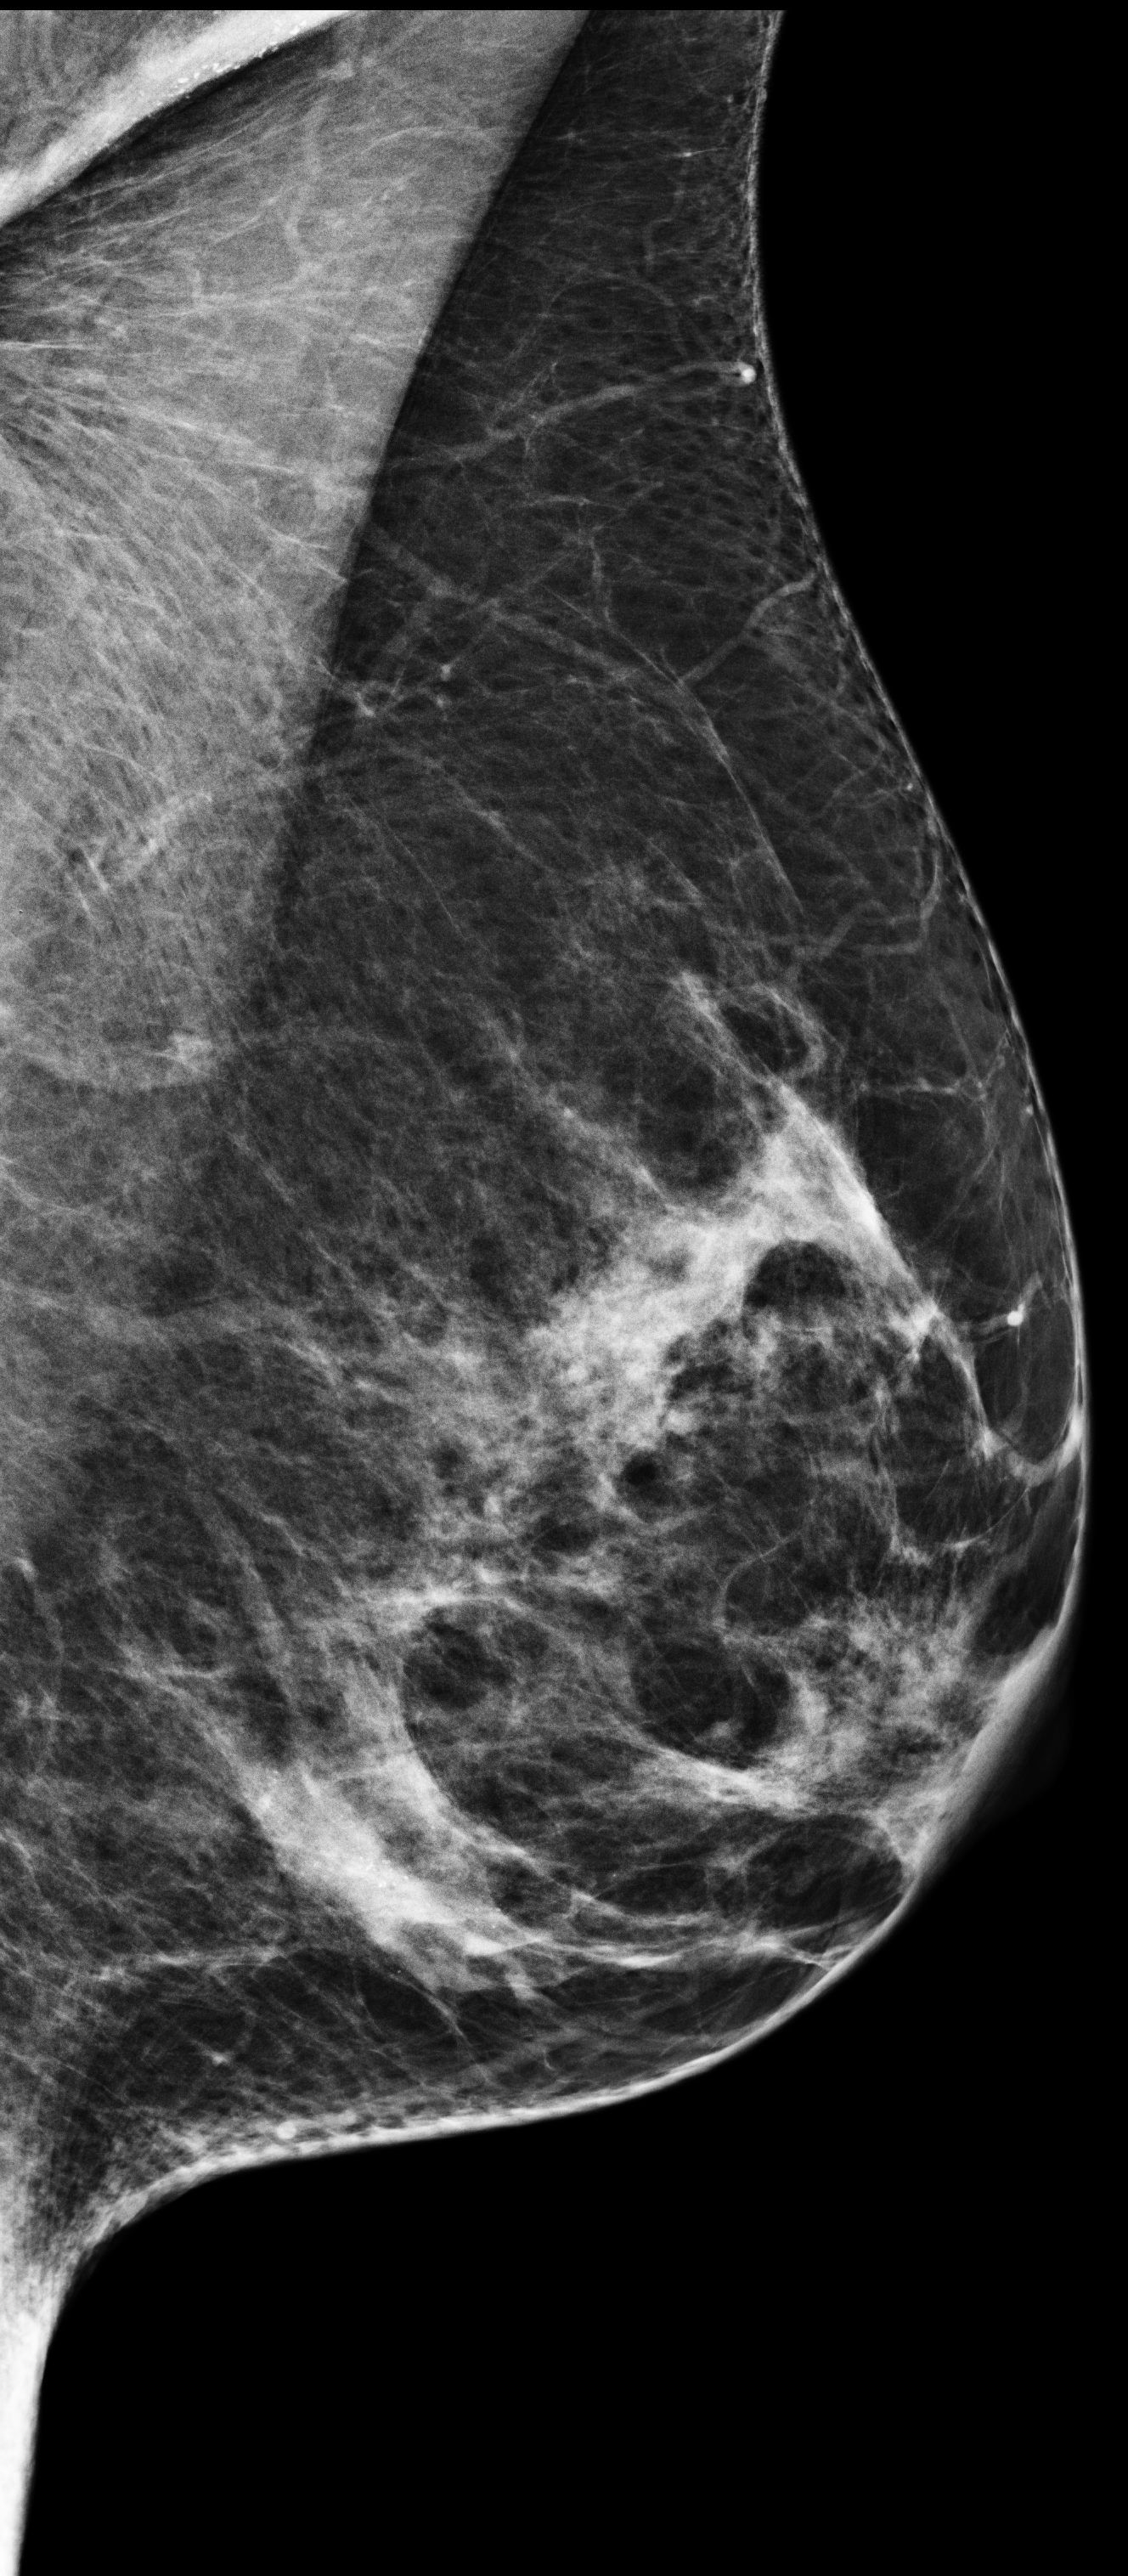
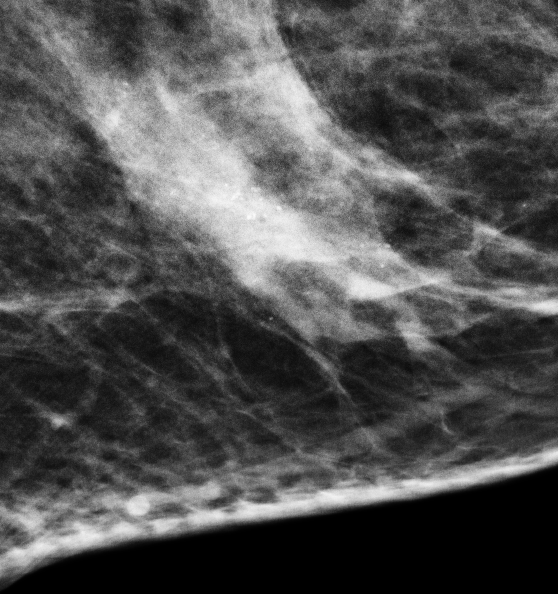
Left mediolateral oblique mammogram.
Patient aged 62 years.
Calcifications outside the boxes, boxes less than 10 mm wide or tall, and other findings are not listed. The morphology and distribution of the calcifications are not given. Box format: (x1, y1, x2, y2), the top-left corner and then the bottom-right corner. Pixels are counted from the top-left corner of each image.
The radiologists marked calcifications in image 1: (341, 1823, 549, 1975).
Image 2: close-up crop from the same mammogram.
Marked in image 2: calcifications, at (203, 144, 447, 323).